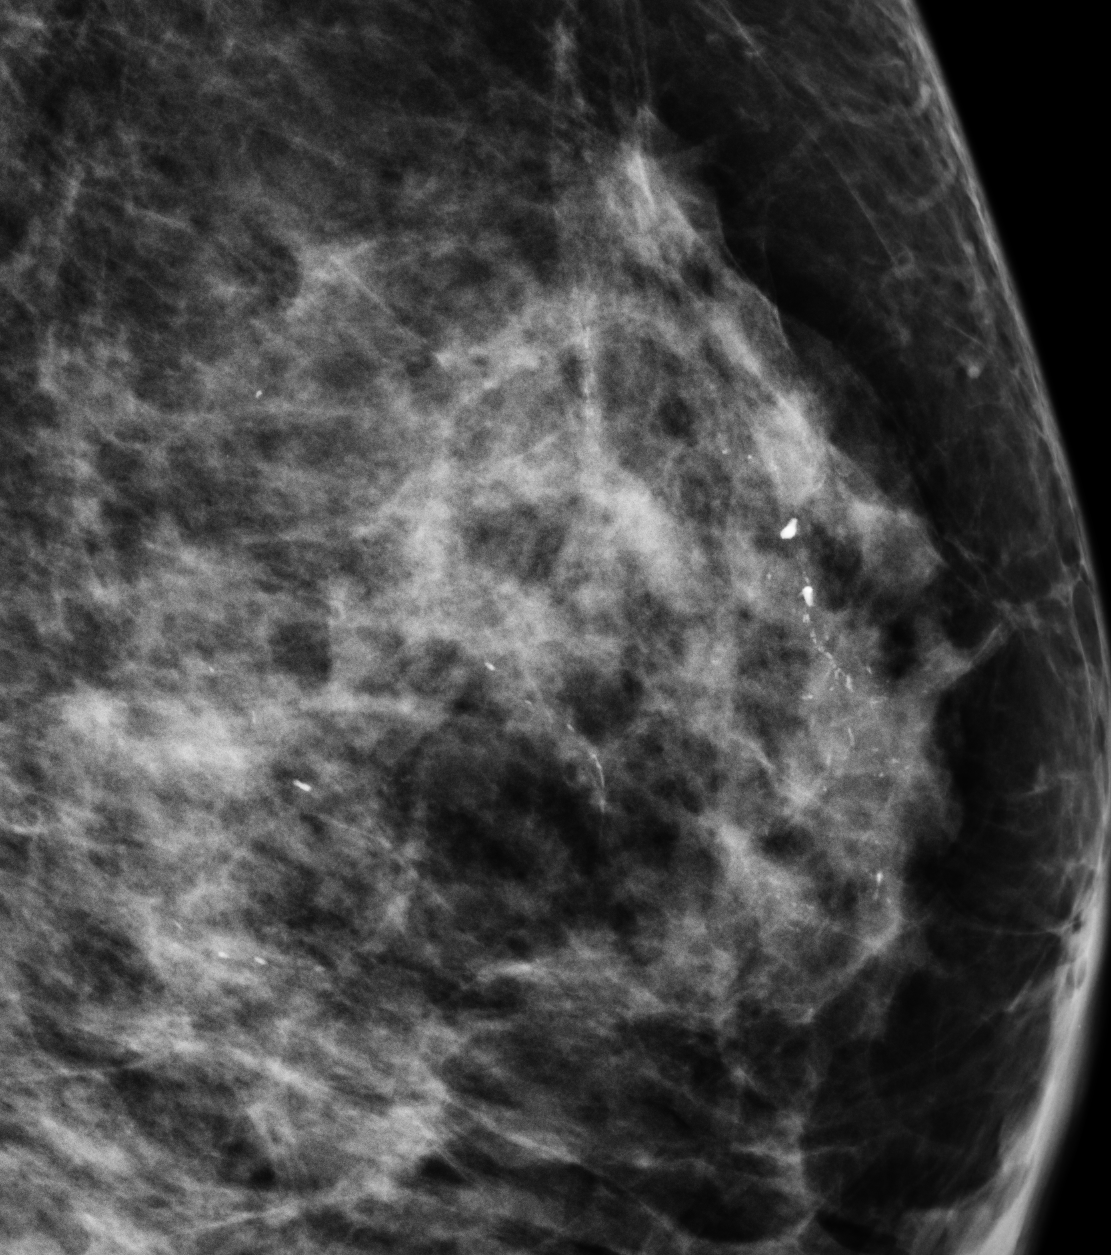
This image is cropped from a mammogram.
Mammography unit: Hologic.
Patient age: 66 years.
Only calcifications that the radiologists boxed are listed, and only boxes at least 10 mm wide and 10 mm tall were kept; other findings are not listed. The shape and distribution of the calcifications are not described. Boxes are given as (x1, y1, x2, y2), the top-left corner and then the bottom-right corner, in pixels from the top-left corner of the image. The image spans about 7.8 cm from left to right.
Calcifications are marked (one box): (478, 429, 964, 951).
Size of the box: about 34 x 37 mm (width x height).